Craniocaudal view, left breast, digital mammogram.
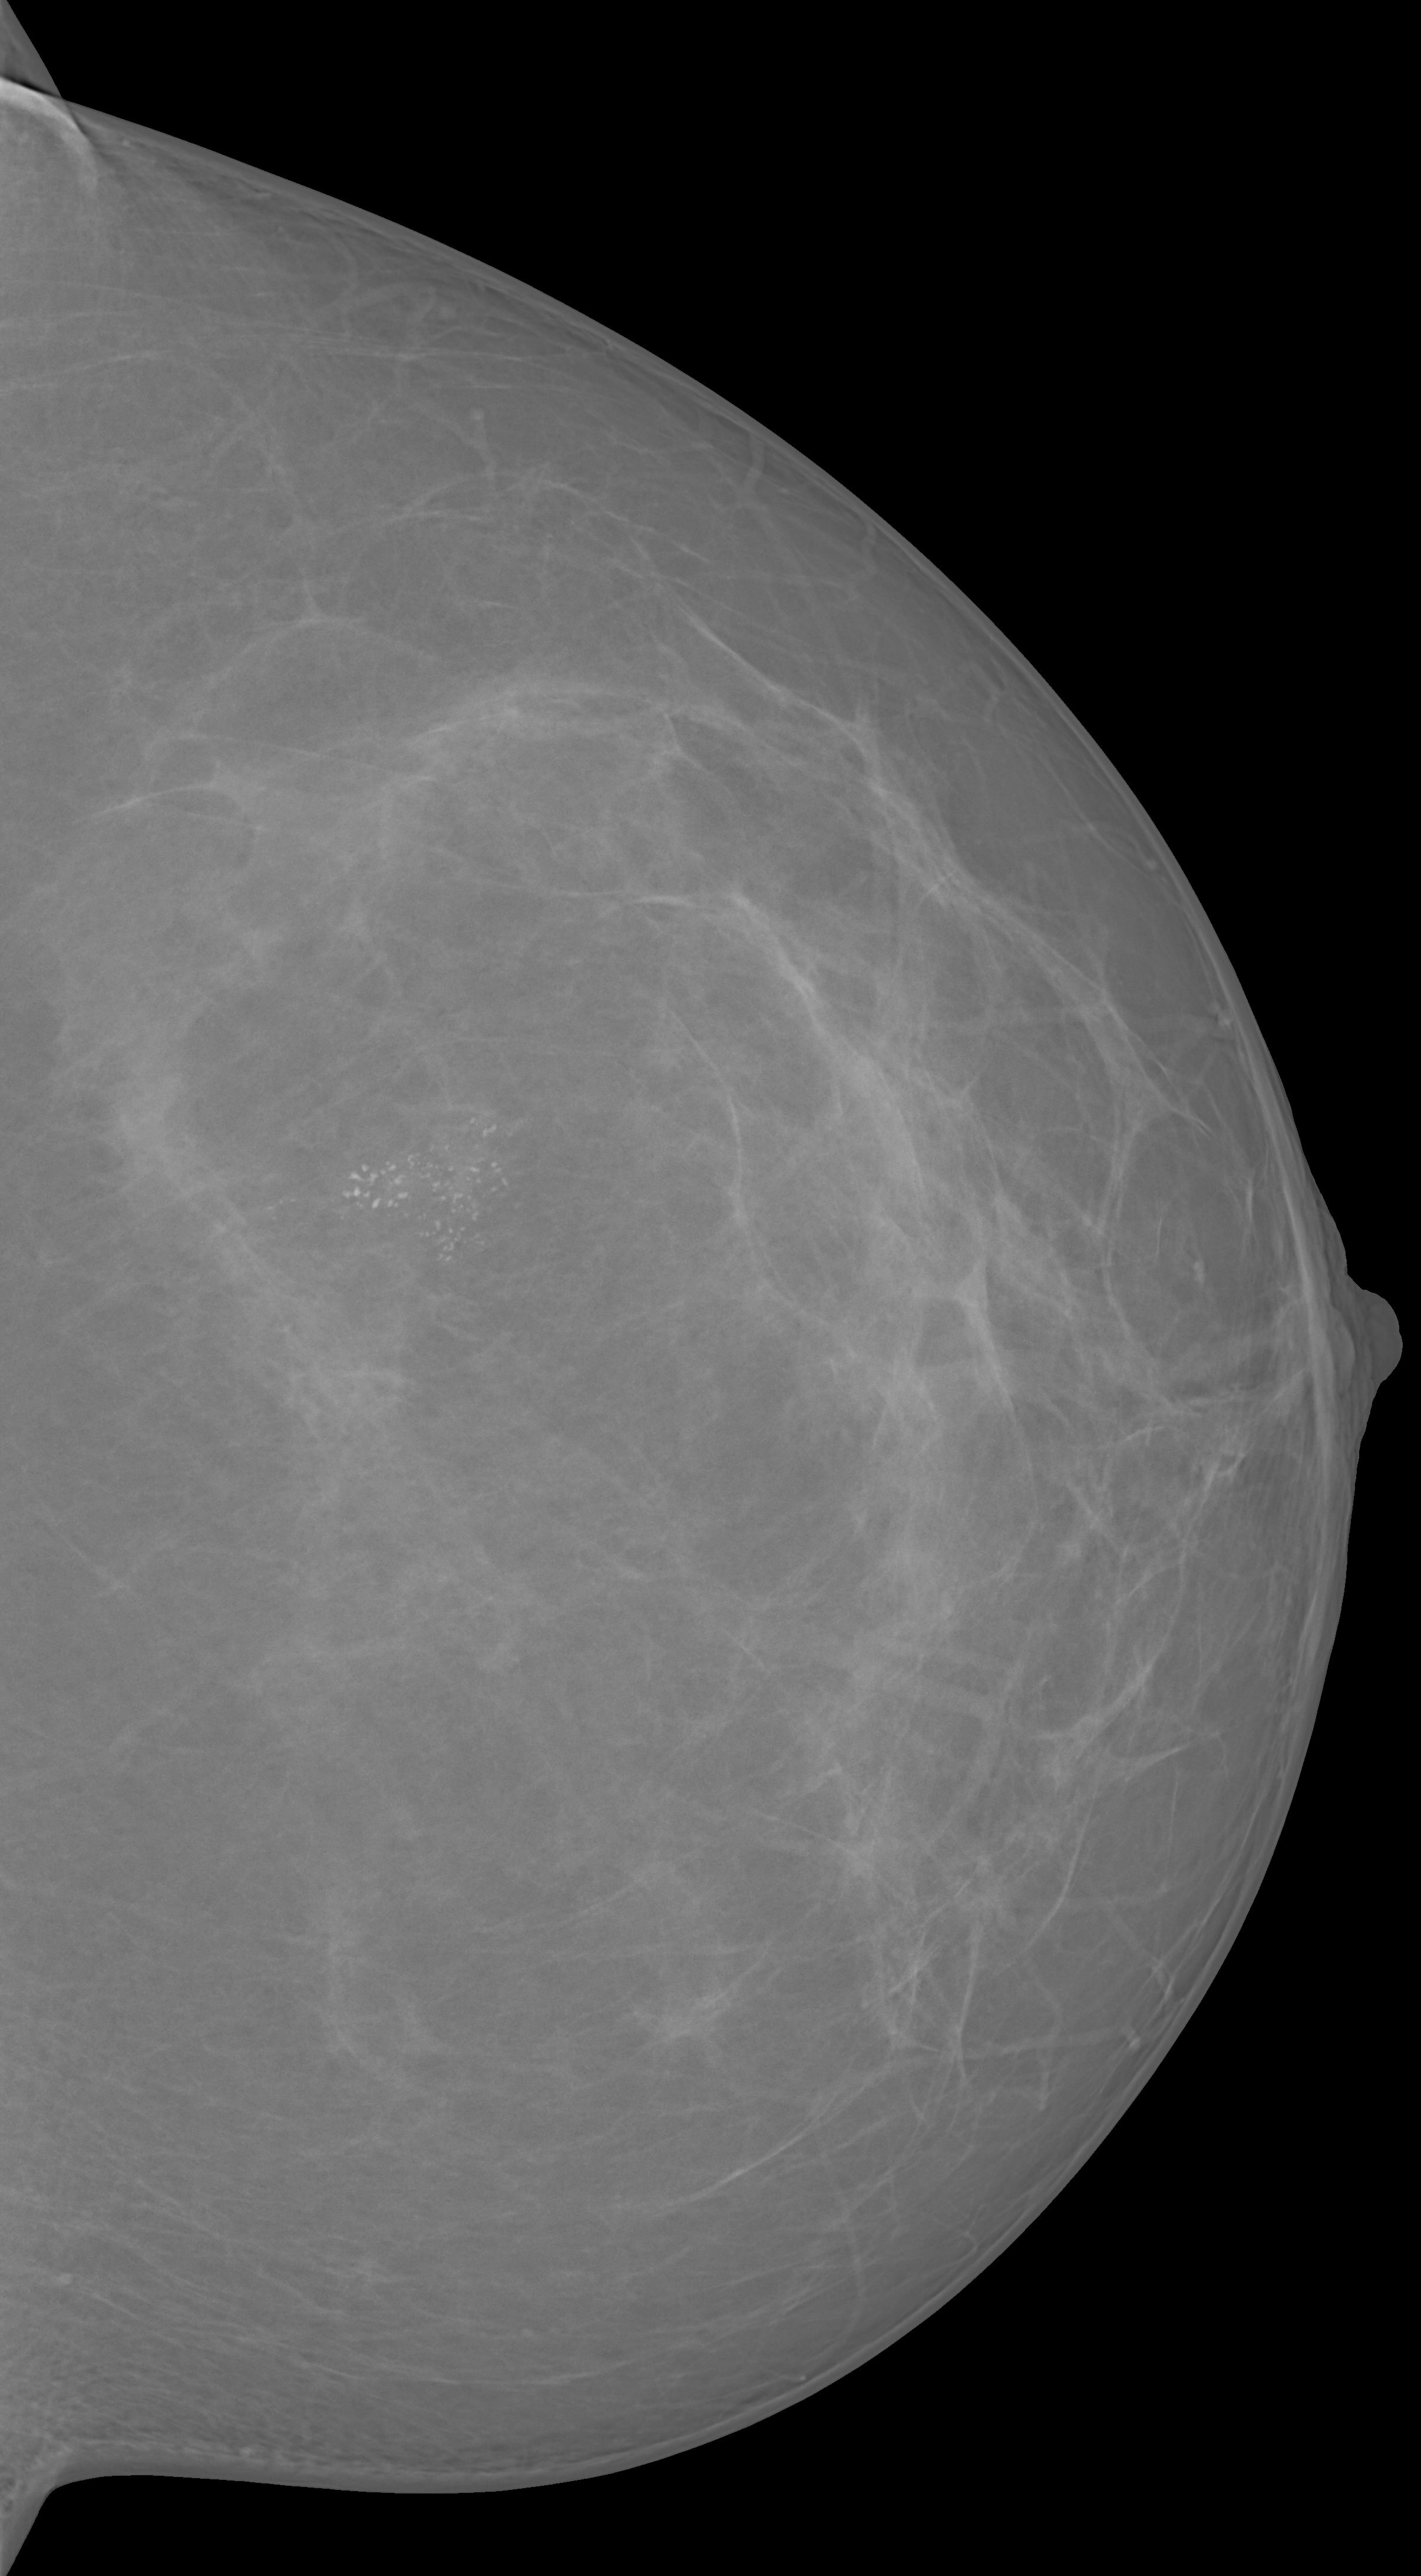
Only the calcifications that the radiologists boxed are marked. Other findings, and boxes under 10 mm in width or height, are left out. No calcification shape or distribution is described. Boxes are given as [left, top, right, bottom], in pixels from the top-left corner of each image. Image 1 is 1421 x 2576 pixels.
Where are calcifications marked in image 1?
Calcifications are marked in image 1 (one box): [301, 1109, 536, 1284].
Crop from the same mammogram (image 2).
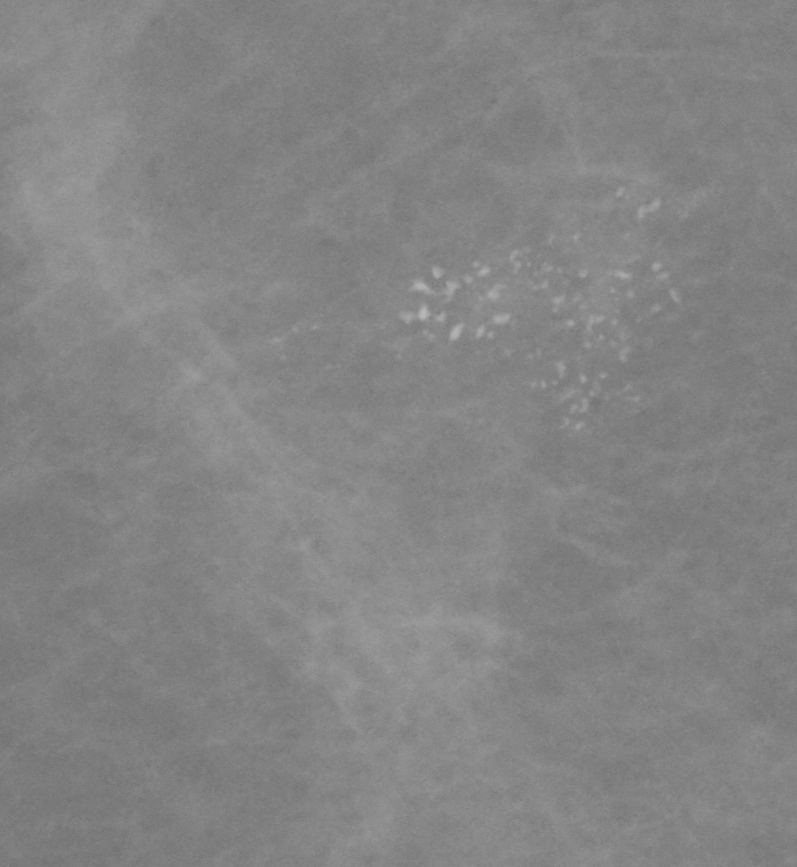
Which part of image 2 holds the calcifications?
In image 2, the box around the marked calcifications lies at [329, 173, 728, 469].